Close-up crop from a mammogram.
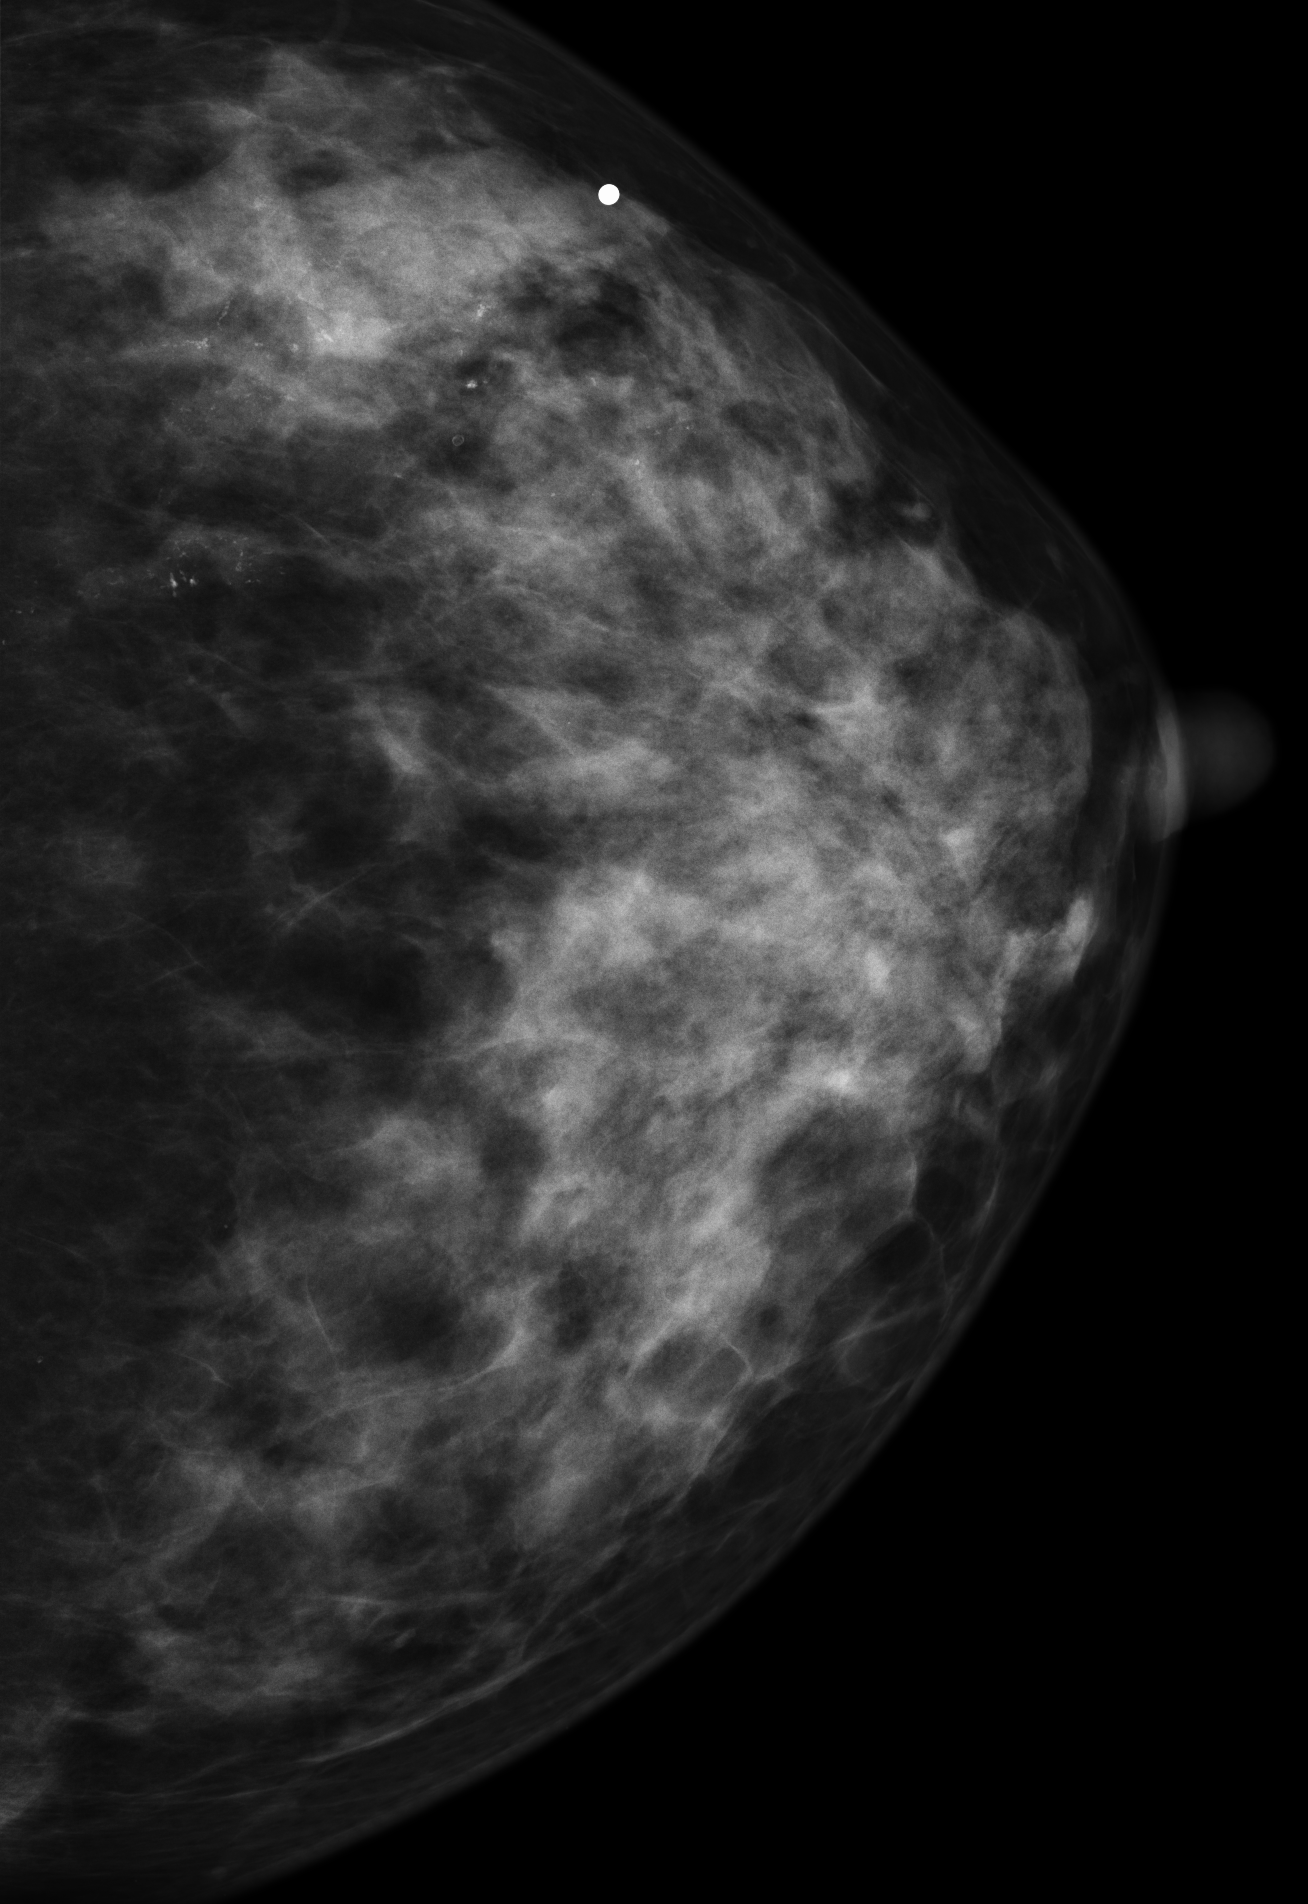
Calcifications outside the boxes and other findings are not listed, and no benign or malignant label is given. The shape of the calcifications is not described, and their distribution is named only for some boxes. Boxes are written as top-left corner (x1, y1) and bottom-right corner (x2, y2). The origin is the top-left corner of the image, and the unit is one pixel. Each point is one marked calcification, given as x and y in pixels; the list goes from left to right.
In the image, one box marks microcalcifications, at {"x1": 1, "y1": 260, "x2": 703, "y2": 619}.
51 individual microcalcifications are marked: {"x": 10, "y": 610}, {"x": 19, "y": 612}, {"x": 32, "y": 611}, {"x": 35, "y": 582}, {"x": 80, "y": 592}, {"x": 96, "y": 596}, {"x": 111, "y": 570}, {"x": 122, "y": 581}, {"x": 150, "y": 574}, {"x": 161, "y": 490}, {"x": 161, "y": 587}, {"x": 167, "y": 558}, {"x": 169, "y": 502}, {"x": 174, "y": 583}, {"x": 174, "y": 594}, {"x": 175, "y": 345}, {"x": 181, "y": 409}, {"x": 183, "y": 553}, {"x": 184, "y": 578}, {"x": 191, "y": 580}, {"x": 199, "y": 347}, {"x": 203, "y": 342}, {"x": 206, "y": 546}, {"x": 212, "y": 408}, {"x": 225, "y": 313}, {"x": 228, "y": 302}, {"x": 229, "y": 583}, {"x": 234, "y": 542}, {"x": 237, "y": 568}, {"x": 241, "y": 554}, {"x": 245, "y": 538}, {"x": 247, "y": 395}, {"x": 249, "y": 581}, {"x": 250, "y": 564}, {"x": 256, "y": 344}, {"x": 258, "y": 580}, {"x": 268, "y": 552}, {"x": 281, "y": 572}, {"x": 295, "y": 346}, {"x": 309, "y": 318}, {"x": 329, "y": 338}, {"x": 398, "y": 475}, {"x": 479, "y": 314}, {"x": 485, "y": 381}, {"x": 542, "y": 479}, {"x": 553, "y": 494}, {"x": 594, "y": 382}, {"x": 637, "y": 462}, {"x": 657, "y": 432}, {"x": 670, "y": 429}, {"x": 687, "y": 428}.